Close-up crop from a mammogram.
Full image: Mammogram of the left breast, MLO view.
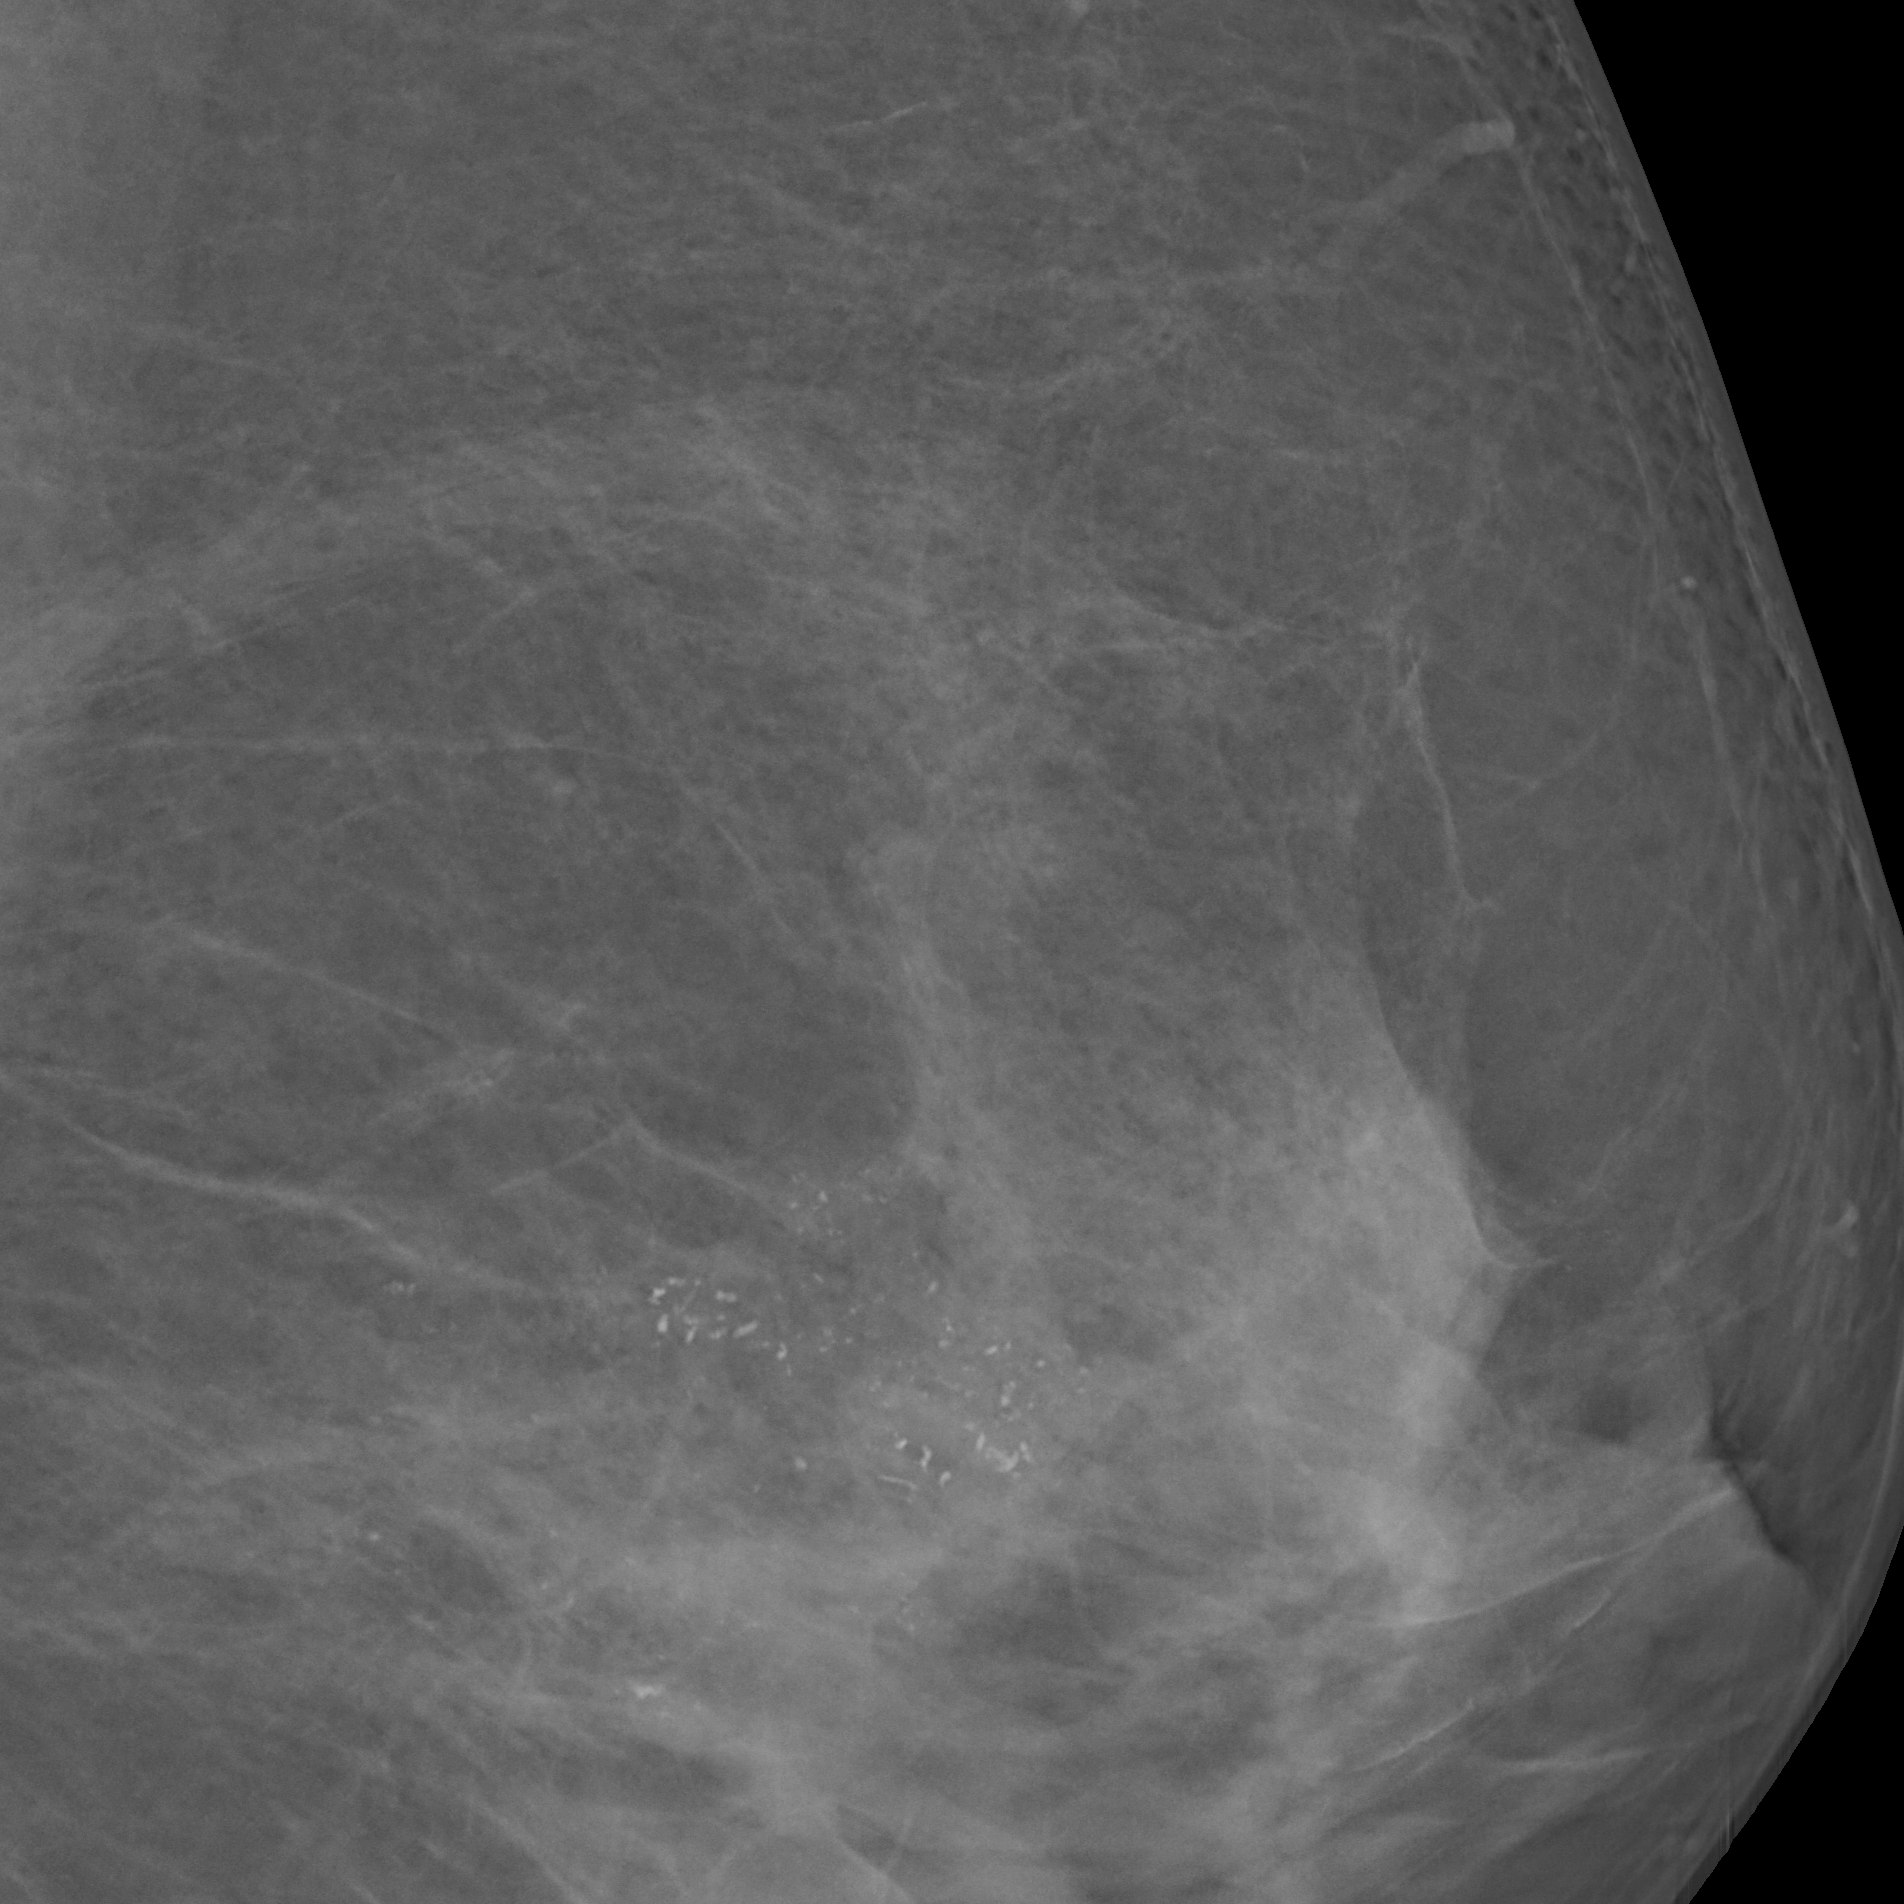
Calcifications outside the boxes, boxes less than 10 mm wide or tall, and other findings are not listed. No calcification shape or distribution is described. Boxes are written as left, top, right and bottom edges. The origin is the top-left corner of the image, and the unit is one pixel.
Calcifications are marked (one box): {"left": 302, "top": 1038, "right": 1092, "bottom": 1741}.